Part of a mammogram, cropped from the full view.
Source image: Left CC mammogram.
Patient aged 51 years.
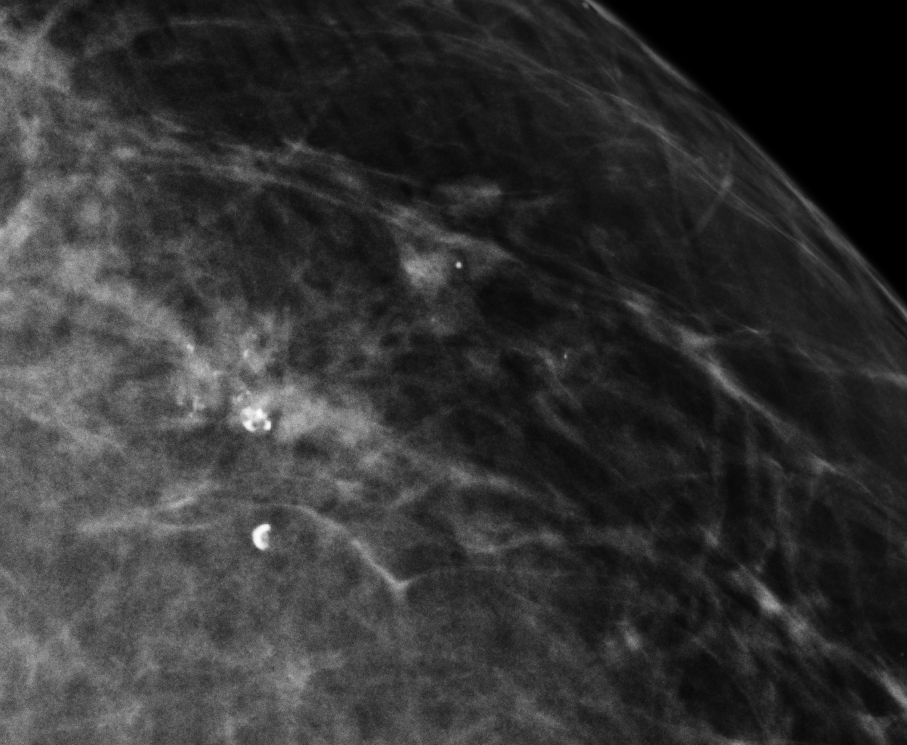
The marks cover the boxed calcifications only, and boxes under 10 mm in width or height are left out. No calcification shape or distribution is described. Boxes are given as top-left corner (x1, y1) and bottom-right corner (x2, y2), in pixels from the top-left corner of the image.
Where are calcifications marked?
In the image, one box marks microcalcifications, at (x1=130, y1=284, x2=330, y2=450).